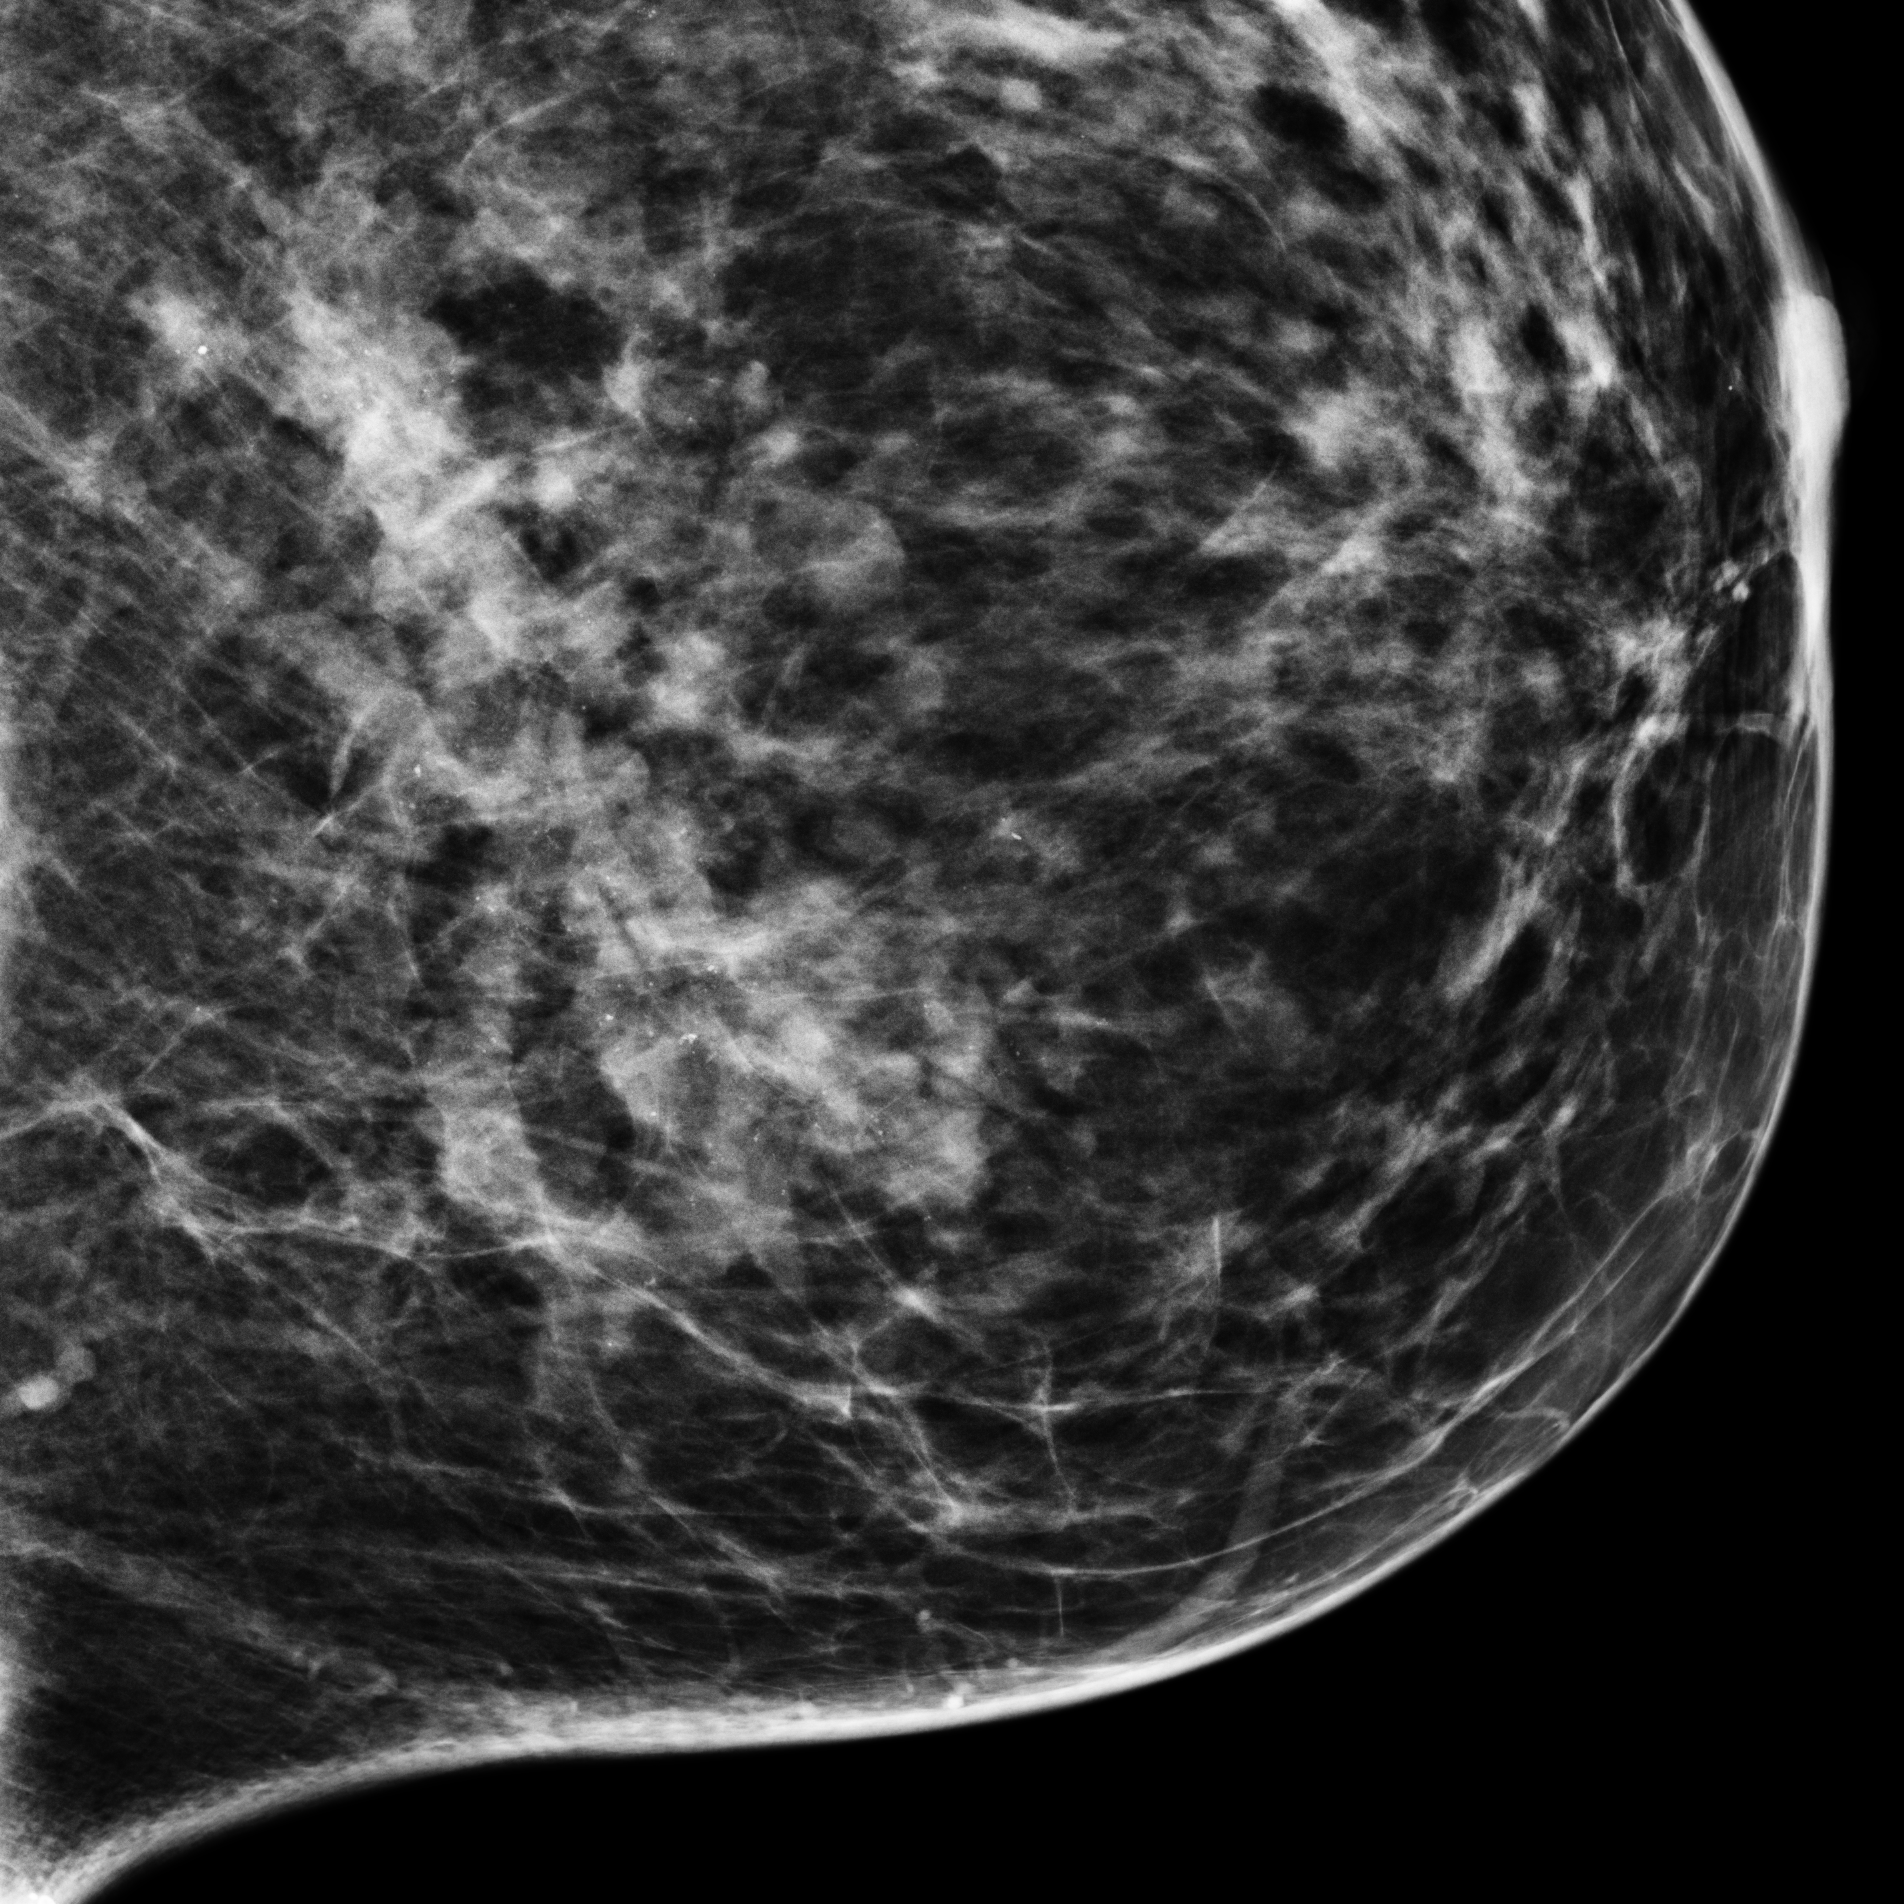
This image is cropped from a mammogram.
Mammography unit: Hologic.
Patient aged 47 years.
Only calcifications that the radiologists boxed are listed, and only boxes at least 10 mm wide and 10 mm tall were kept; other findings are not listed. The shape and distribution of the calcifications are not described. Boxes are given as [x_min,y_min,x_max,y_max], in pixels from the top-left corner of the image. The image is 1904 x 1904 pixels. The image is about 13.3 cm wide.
{"finding": "calcifications", "boxes": [[150,202,1000,1223]], "box_sizes": ["60 x 71 mm"]}